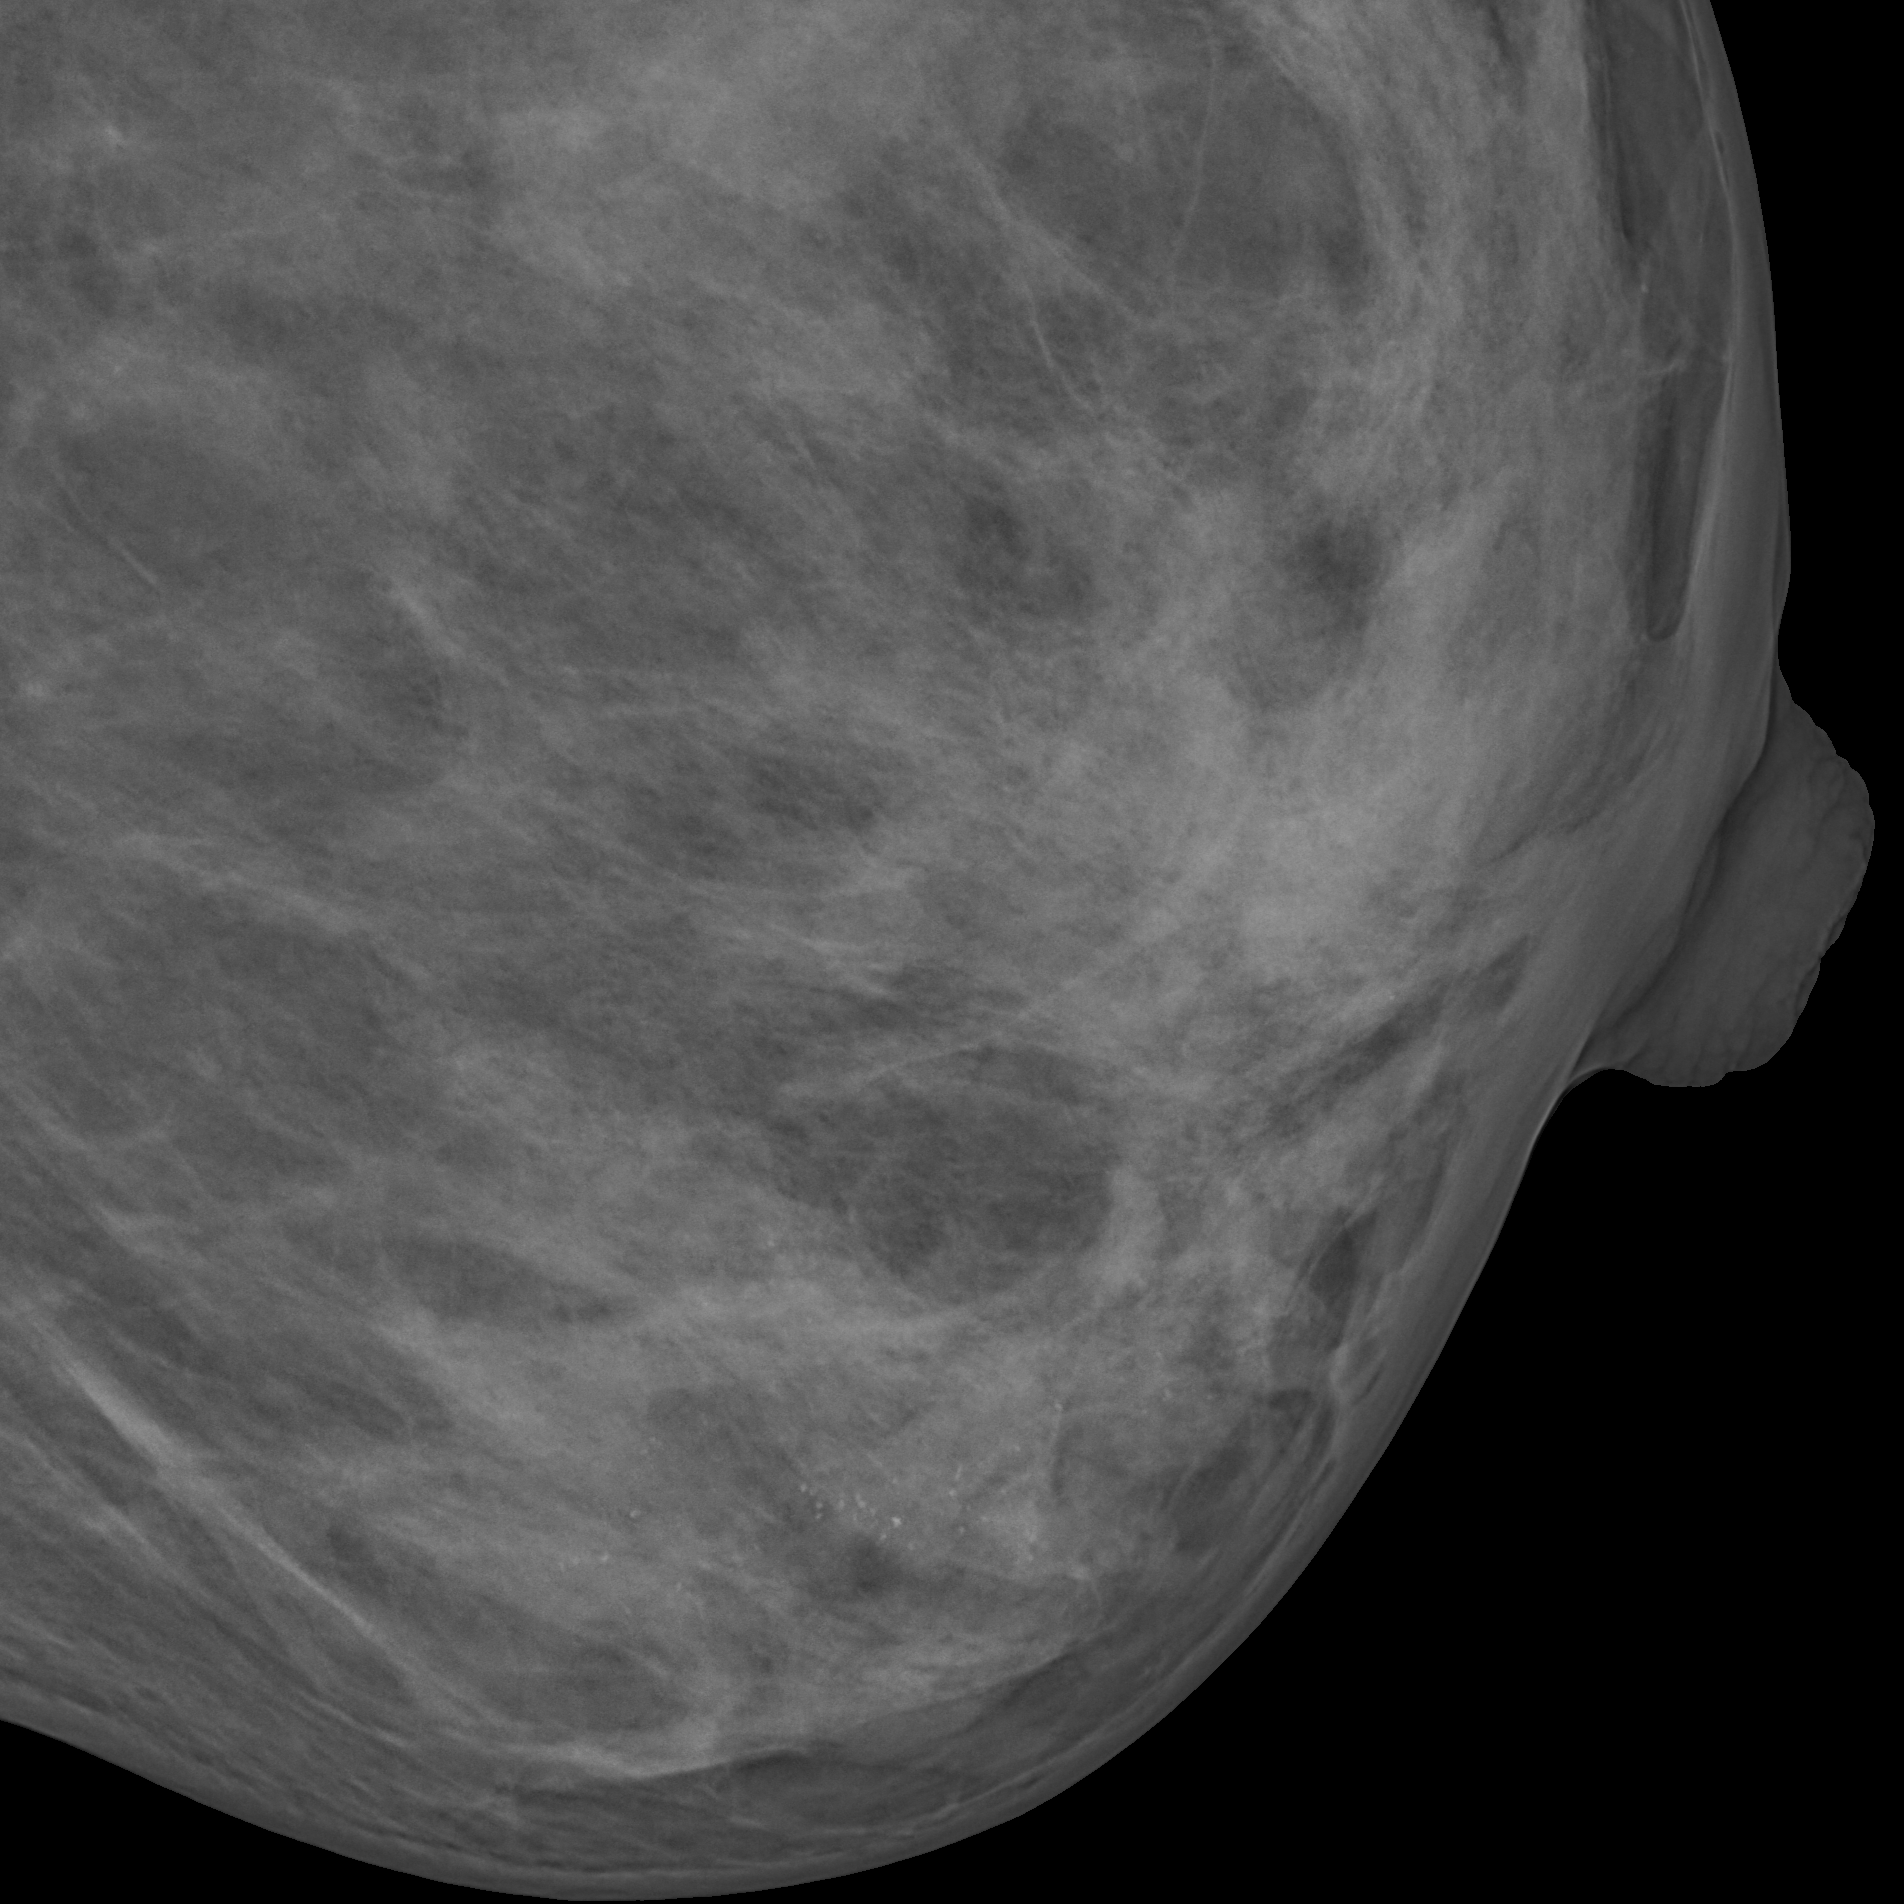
Part of a mammogram, cropped from the full view.
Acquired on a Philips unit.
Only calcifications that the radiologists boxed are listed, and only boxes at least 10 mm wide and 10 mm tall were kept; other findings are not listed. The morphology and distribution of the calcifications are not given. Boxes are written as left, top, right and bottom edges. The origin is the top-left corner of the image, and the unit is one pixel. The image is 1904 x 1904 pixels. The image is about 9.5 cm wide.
Marked microcalcifications: {"left": 374, "top": 1319, "right": 1159, "bottom": 1655}
Box size (width x height): about 39 x 17 mm